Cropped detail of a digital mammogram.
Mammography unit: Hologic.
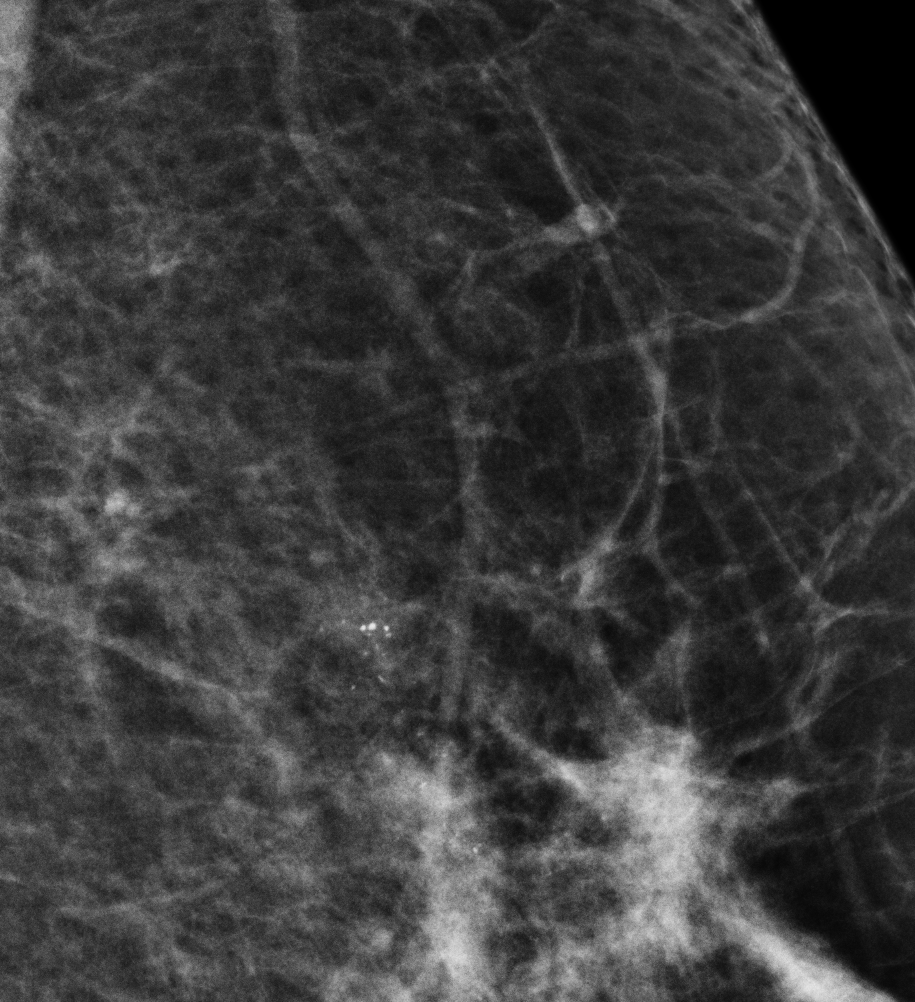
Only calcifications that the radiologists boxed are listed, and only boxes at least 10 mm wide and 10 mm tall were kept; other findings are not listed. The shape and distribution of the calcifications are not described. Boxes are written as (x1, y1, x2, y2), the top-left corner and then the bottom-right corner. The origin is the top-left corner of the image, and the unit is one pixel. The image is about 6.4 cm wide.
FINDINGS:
In the image, one box marks calcifications, at (254, 543, 522, 870).
Size of the box: about 19 x 23 mm (width x height).